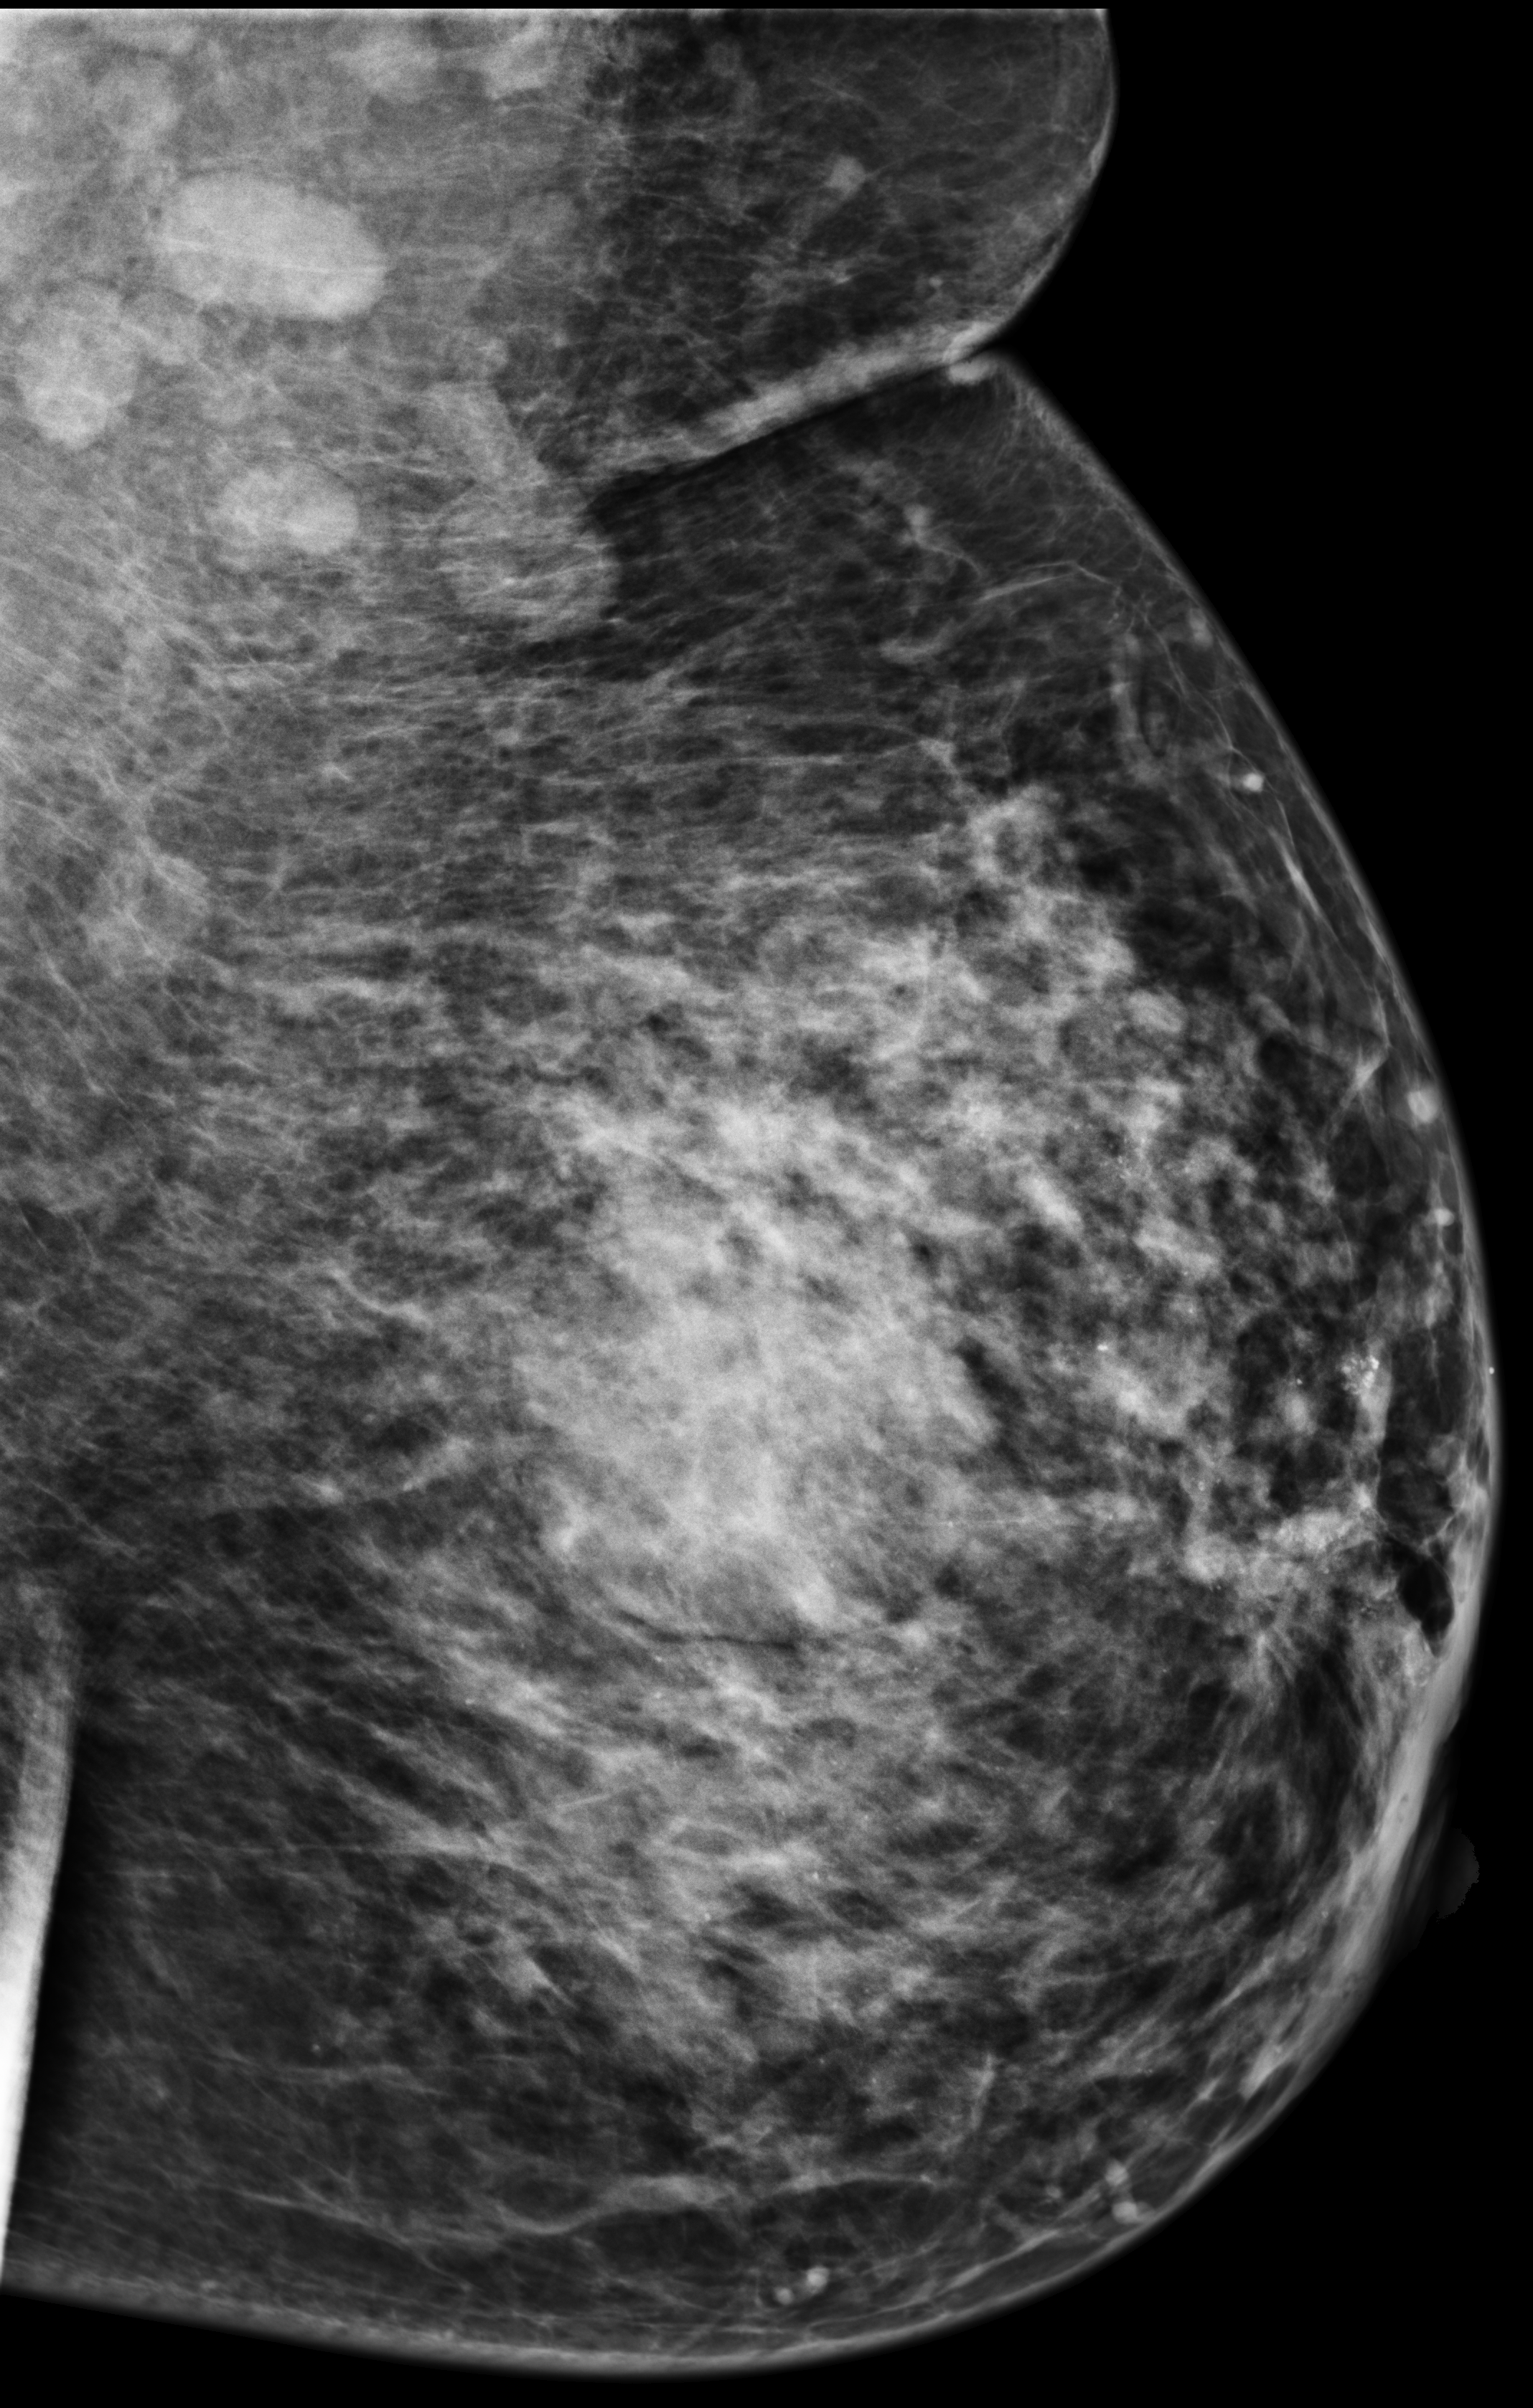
Digital mammography, left breast, MLO projection.
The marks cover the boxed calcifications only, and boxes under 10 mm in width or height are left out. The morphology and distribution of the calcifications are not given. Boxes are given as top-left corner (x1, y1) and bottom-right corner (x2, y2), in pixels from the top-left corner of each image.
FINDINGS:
In image 1, two boxes mark microcalcifications, at (x1=859, y1=984, x2=1219, y2=1218) and (x1=1059, y1=1354, x2=1493, y2=1745).
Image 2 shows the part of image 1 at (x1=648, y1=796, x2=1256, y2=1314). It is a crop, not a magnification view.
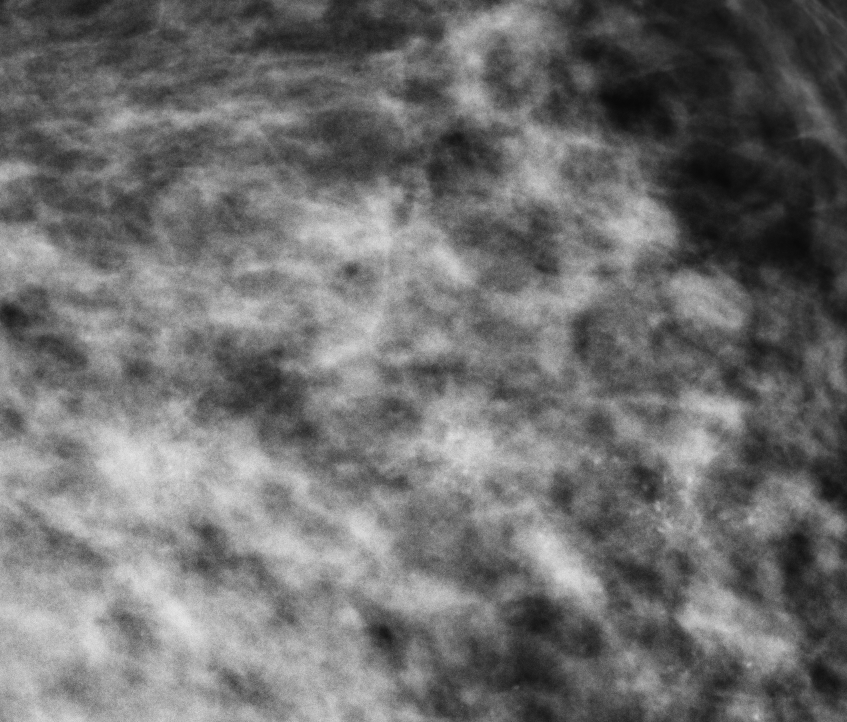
The radiologists marked microcalcifications in image 2: (x1=294, y1=261, x2=795, y2=588).
Image 2 contains the first of the boxes listed for image 1.
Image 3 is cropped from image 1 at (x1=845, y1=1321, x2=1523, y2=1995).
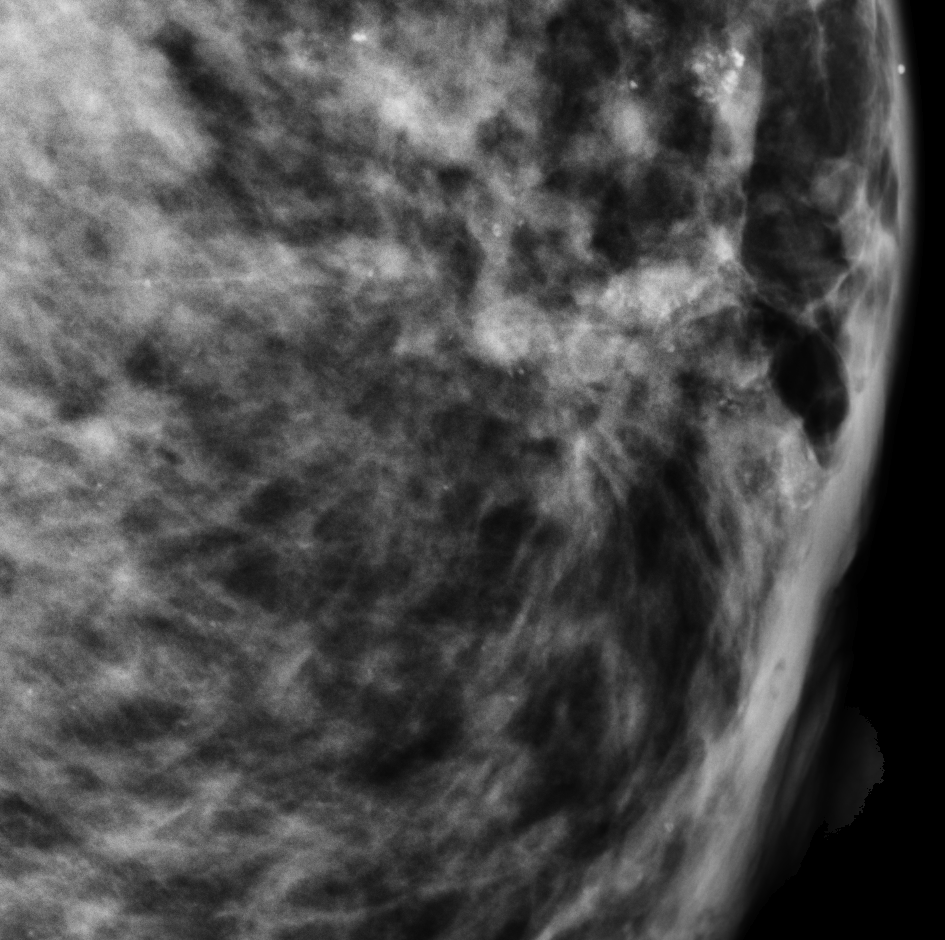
Within this crop (image 3) the box around the marked calcifications lies at (x1=298, y1=46, x2=903, y2=591).
Image 3 contains the second of the boxes listed for image 1.